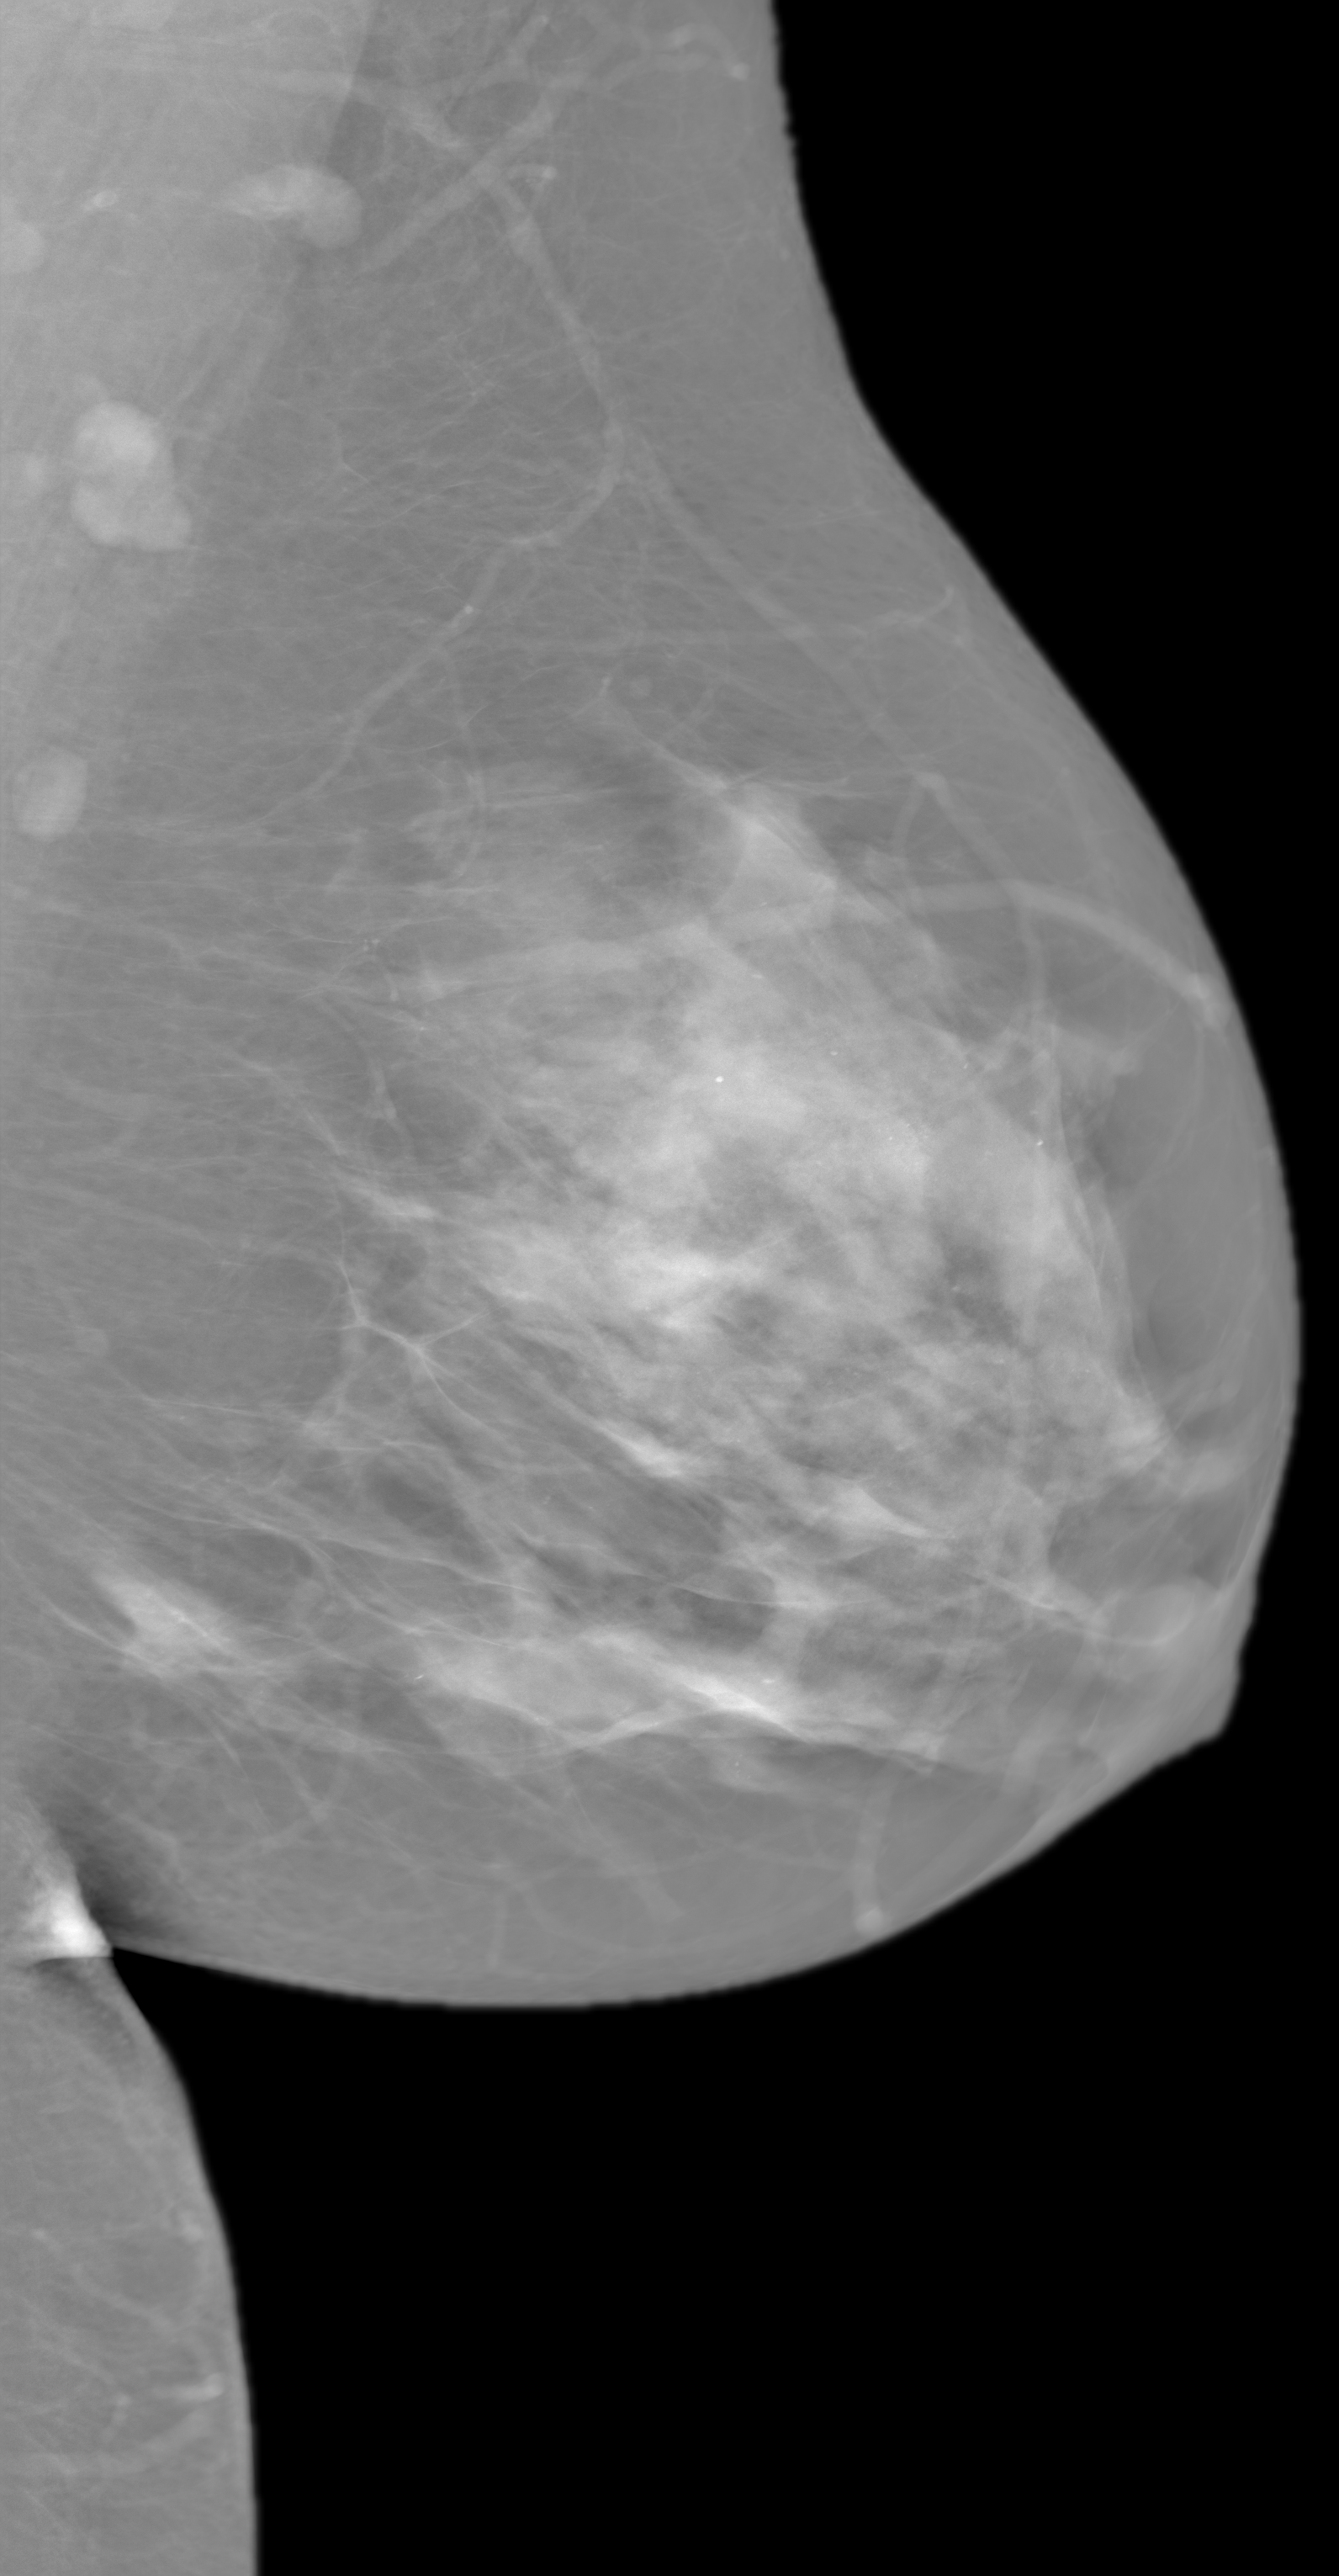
Mediolateral oblique (MLO) view, left breast, digital mammogram.
The image comes from a GE system.
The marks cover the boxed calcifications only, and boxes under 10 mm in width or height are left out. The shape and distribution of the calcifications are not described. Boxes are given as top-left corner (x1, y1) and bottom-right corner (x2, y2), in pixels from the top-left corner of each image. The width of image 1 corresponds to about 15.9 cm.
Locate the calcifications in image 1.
Marked in image 1: calcifications, at (x1=792, y1=1032, x2=1057, y2=1202).
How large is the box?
The box measures about 32 x 20 mm (width x height).
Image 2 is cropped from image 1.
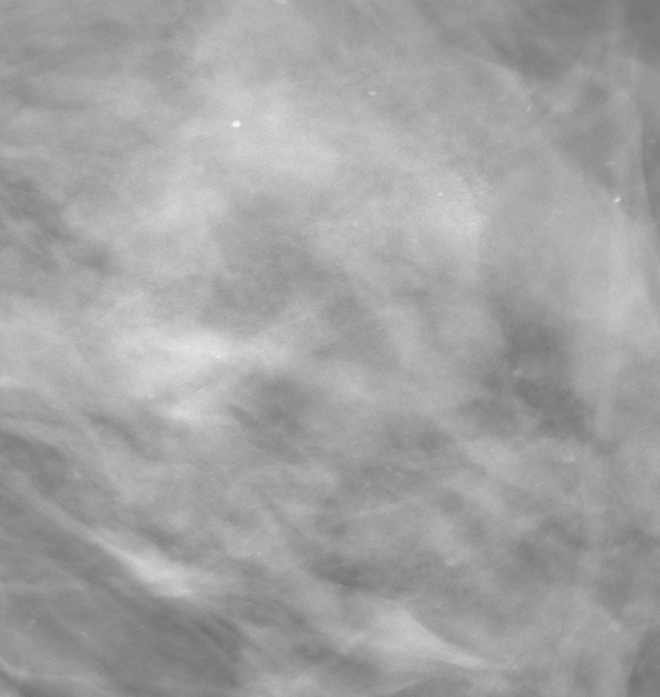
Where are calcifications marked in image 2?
Marked in image 2: calcifications, at (x1=323, y1=68, x2=638, y2=270).